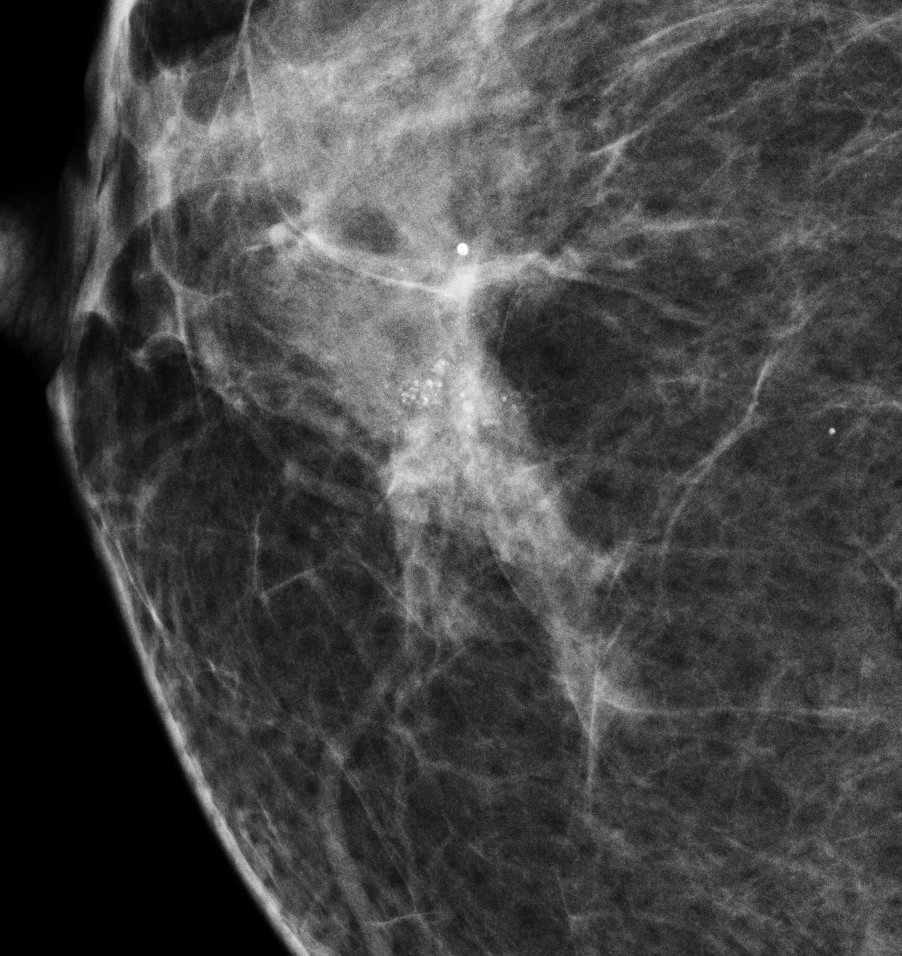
This image is cropped from a mammogram.
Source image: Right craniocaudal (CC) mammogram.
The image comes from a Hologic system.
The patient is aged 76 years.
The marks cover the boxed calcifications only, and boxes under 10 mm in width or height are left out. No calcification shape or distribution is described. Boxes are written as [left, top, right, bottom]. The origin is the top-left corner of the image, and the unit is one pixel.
In the image, one box marks calcifications, at [328, 339, 553, 506].